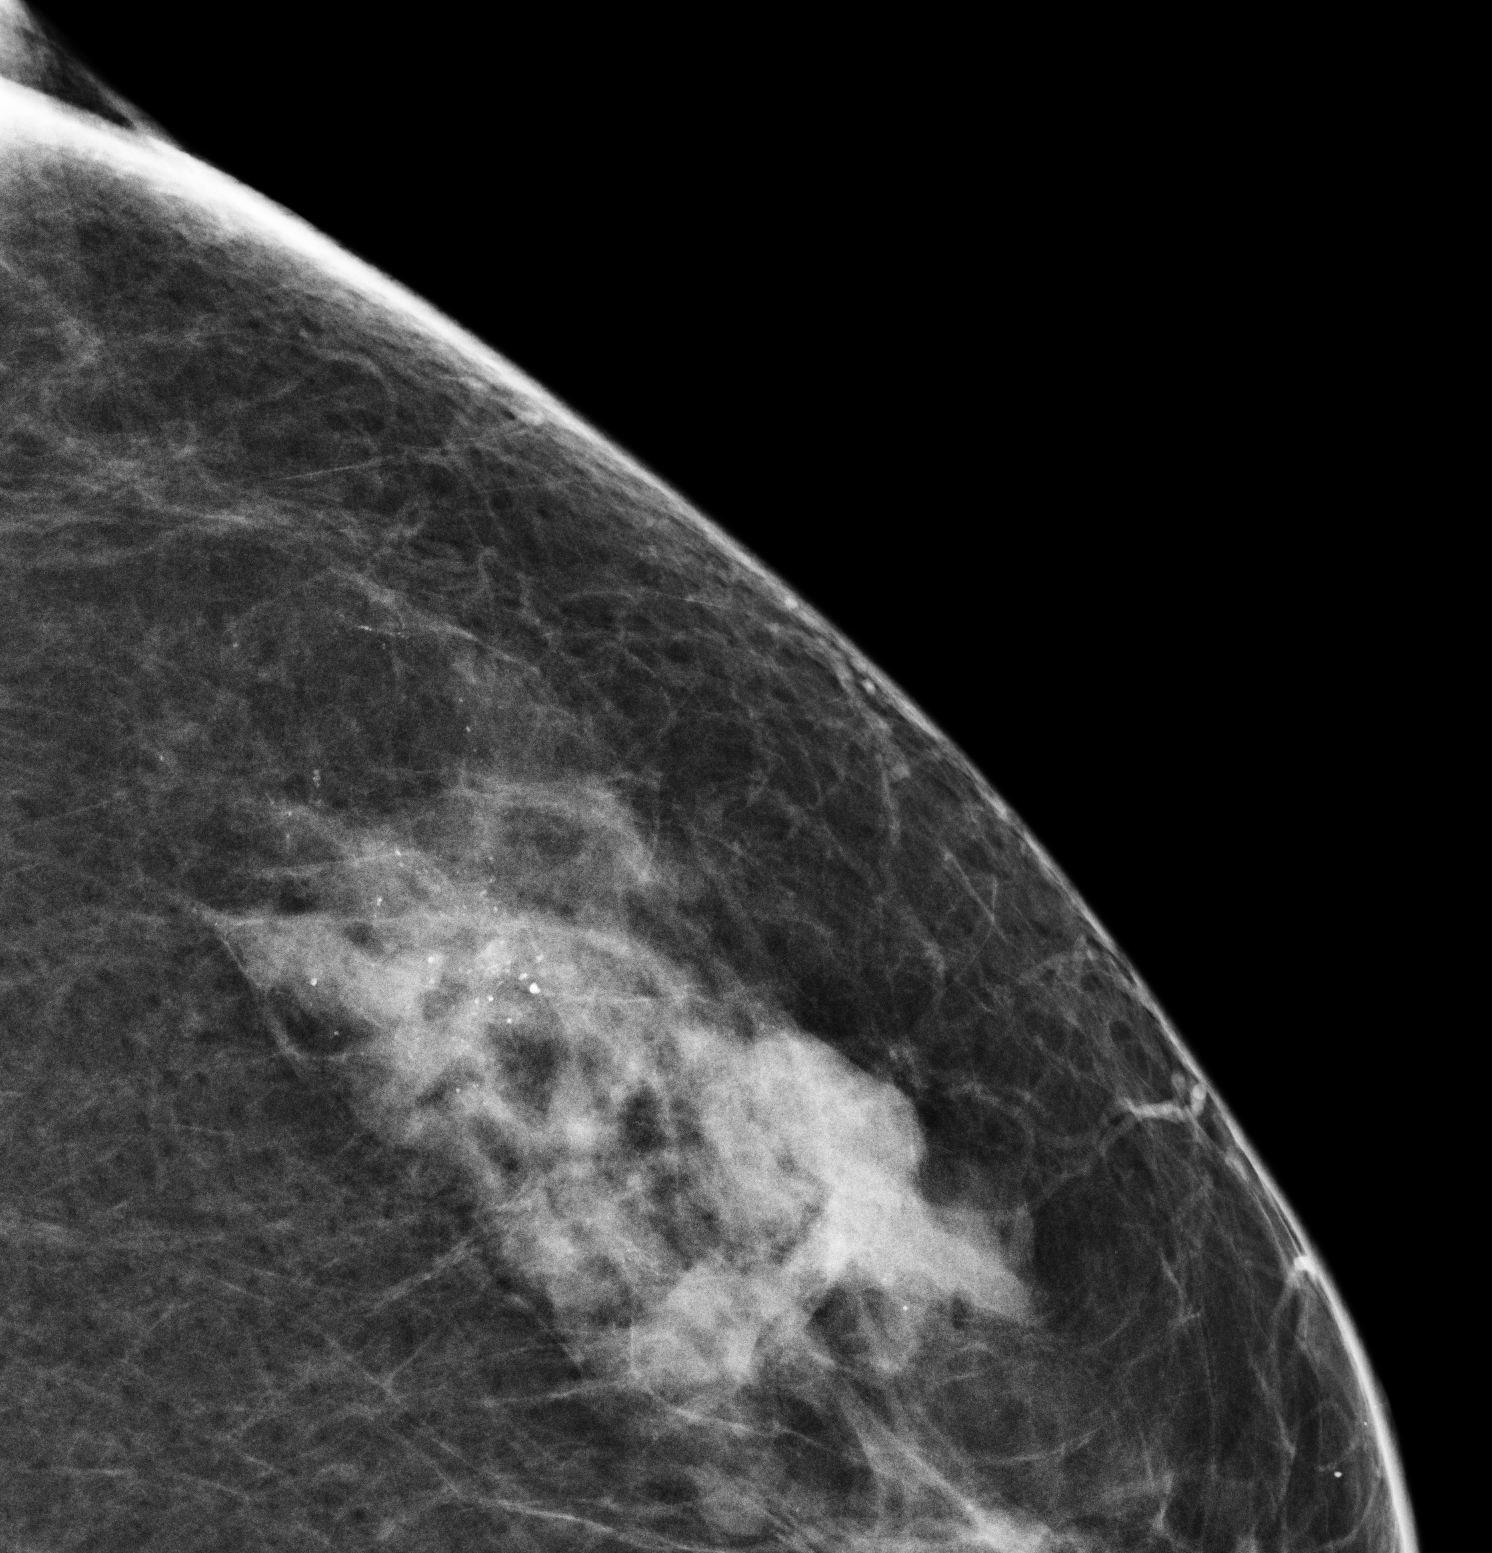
Cropped detail of a digital mammogram.
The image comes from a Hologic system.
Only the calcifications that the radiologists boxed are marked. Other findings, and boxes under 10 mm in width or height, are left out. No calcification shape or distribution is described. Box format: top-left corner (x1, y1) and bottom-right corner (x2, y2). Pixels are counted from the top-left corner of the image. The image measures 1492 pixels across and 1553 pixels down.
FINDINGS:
The radiologists marked calcifications: {"x1": 205, "y1": 574, "x2": 611, "y2": 1118}.